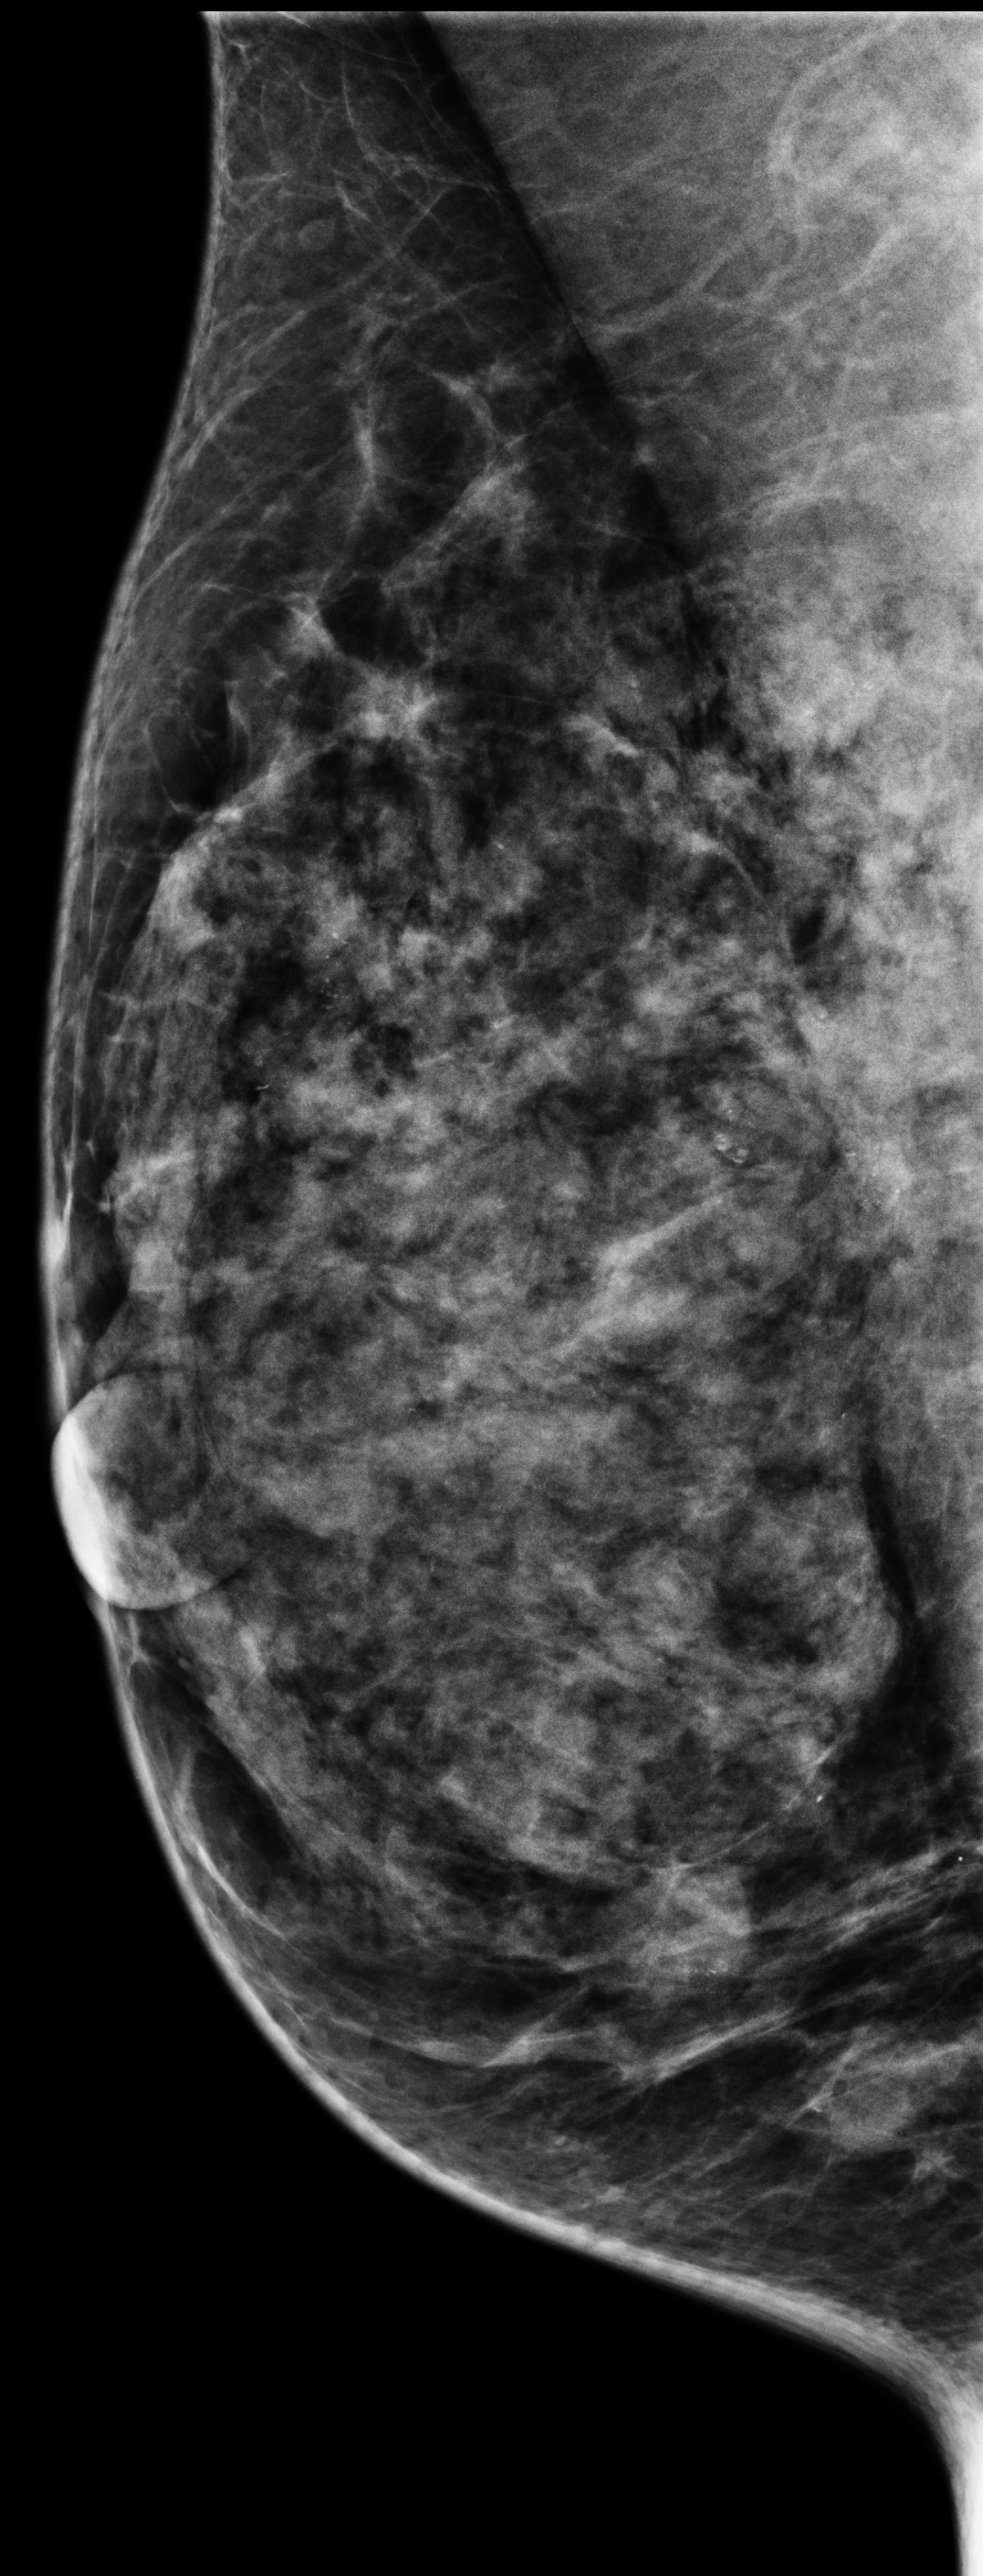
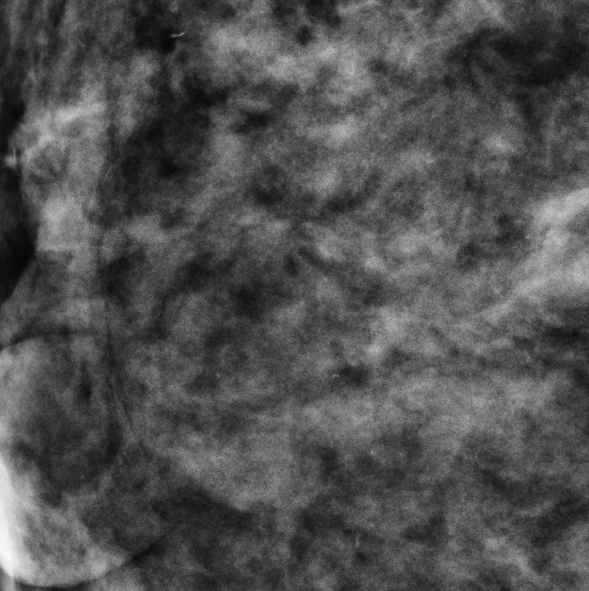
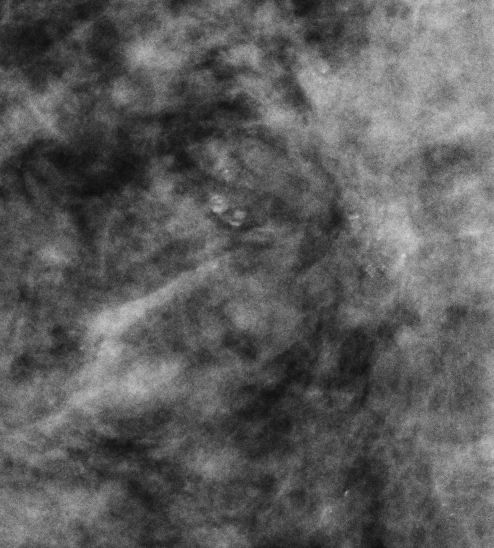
Mammogram of the right breast, mediolateral oblique view.
The image comes from a Hologic system.
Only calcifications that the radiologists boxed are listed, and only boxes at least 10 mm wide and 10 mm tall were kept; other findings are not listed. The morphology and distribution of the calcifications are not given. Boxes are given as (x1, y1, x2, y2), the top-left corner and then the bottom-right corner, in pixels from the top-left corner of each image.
The radiologists marked calcifications in image 1: (238, 1173, 485, 1385) and (700, 1037, 971, 1319).
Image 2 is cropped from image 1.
Within this crop (image 2) the box around the marked calcifications lies at (152, 125, 413, 350).
Image 2 contains the first of the boxes listed for image 1.
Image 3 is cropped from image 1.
In image 3, one box marks calcifications, at (195, 93, 481, 391).
Image 3 contains the second of the boxes listed for image 1.